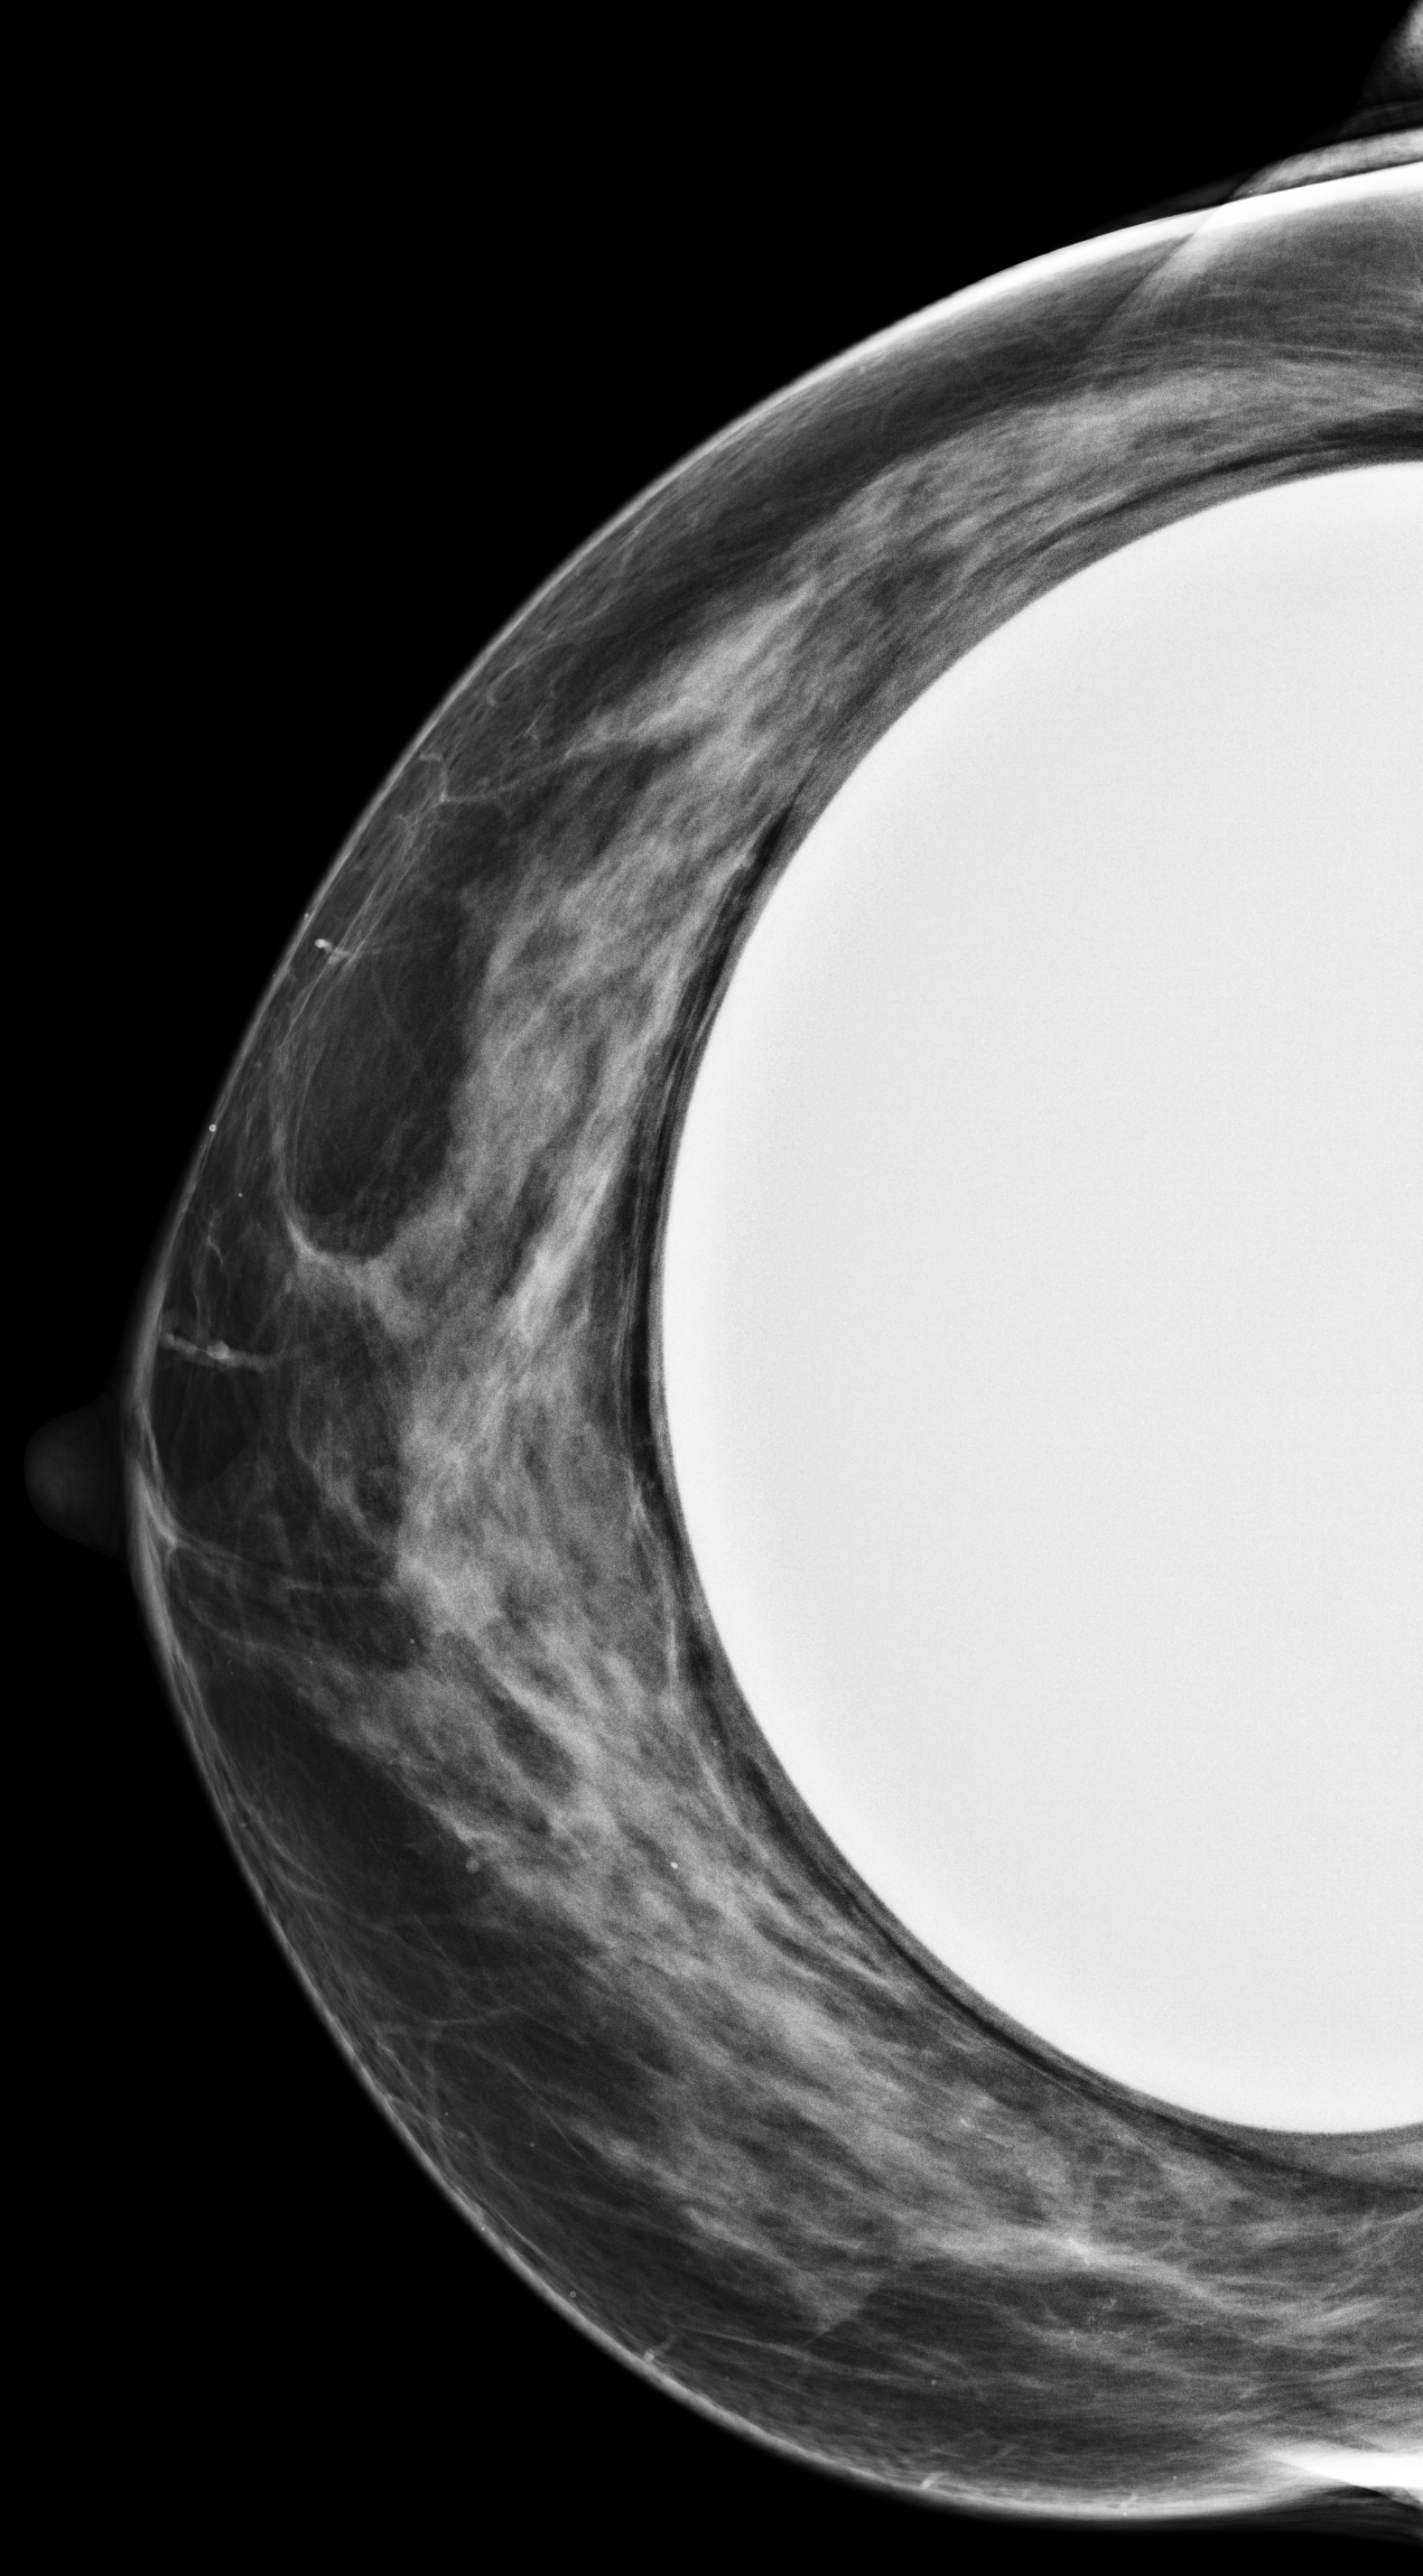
CC view, right breast, digital mammogram.
The image comes from a Hologic system.
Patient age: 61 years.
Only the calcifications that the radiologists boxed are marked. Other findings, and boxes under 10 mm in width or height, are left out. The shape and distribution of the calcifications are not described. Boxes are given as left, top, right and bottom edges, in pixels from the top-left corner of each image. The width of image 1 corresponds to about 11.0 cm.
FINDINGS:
In image 1, one box marks microcalcifications, at {"left": 843, "top": 2057, "right": 1261, "bottom": 2398}.
Size of the box: about 32 x 26 mm (width x height).
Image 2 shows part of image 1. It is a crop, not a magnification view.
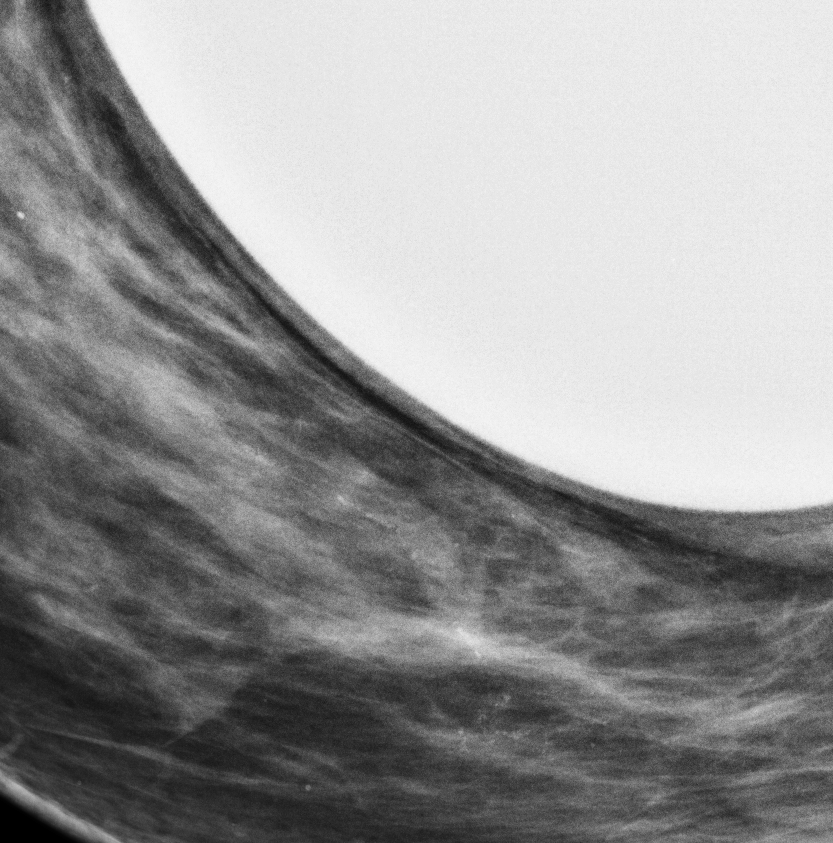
The marked calcifications lie within {"left": 208, "top": 427, "right": 671, "bottom": 805} in image 2.